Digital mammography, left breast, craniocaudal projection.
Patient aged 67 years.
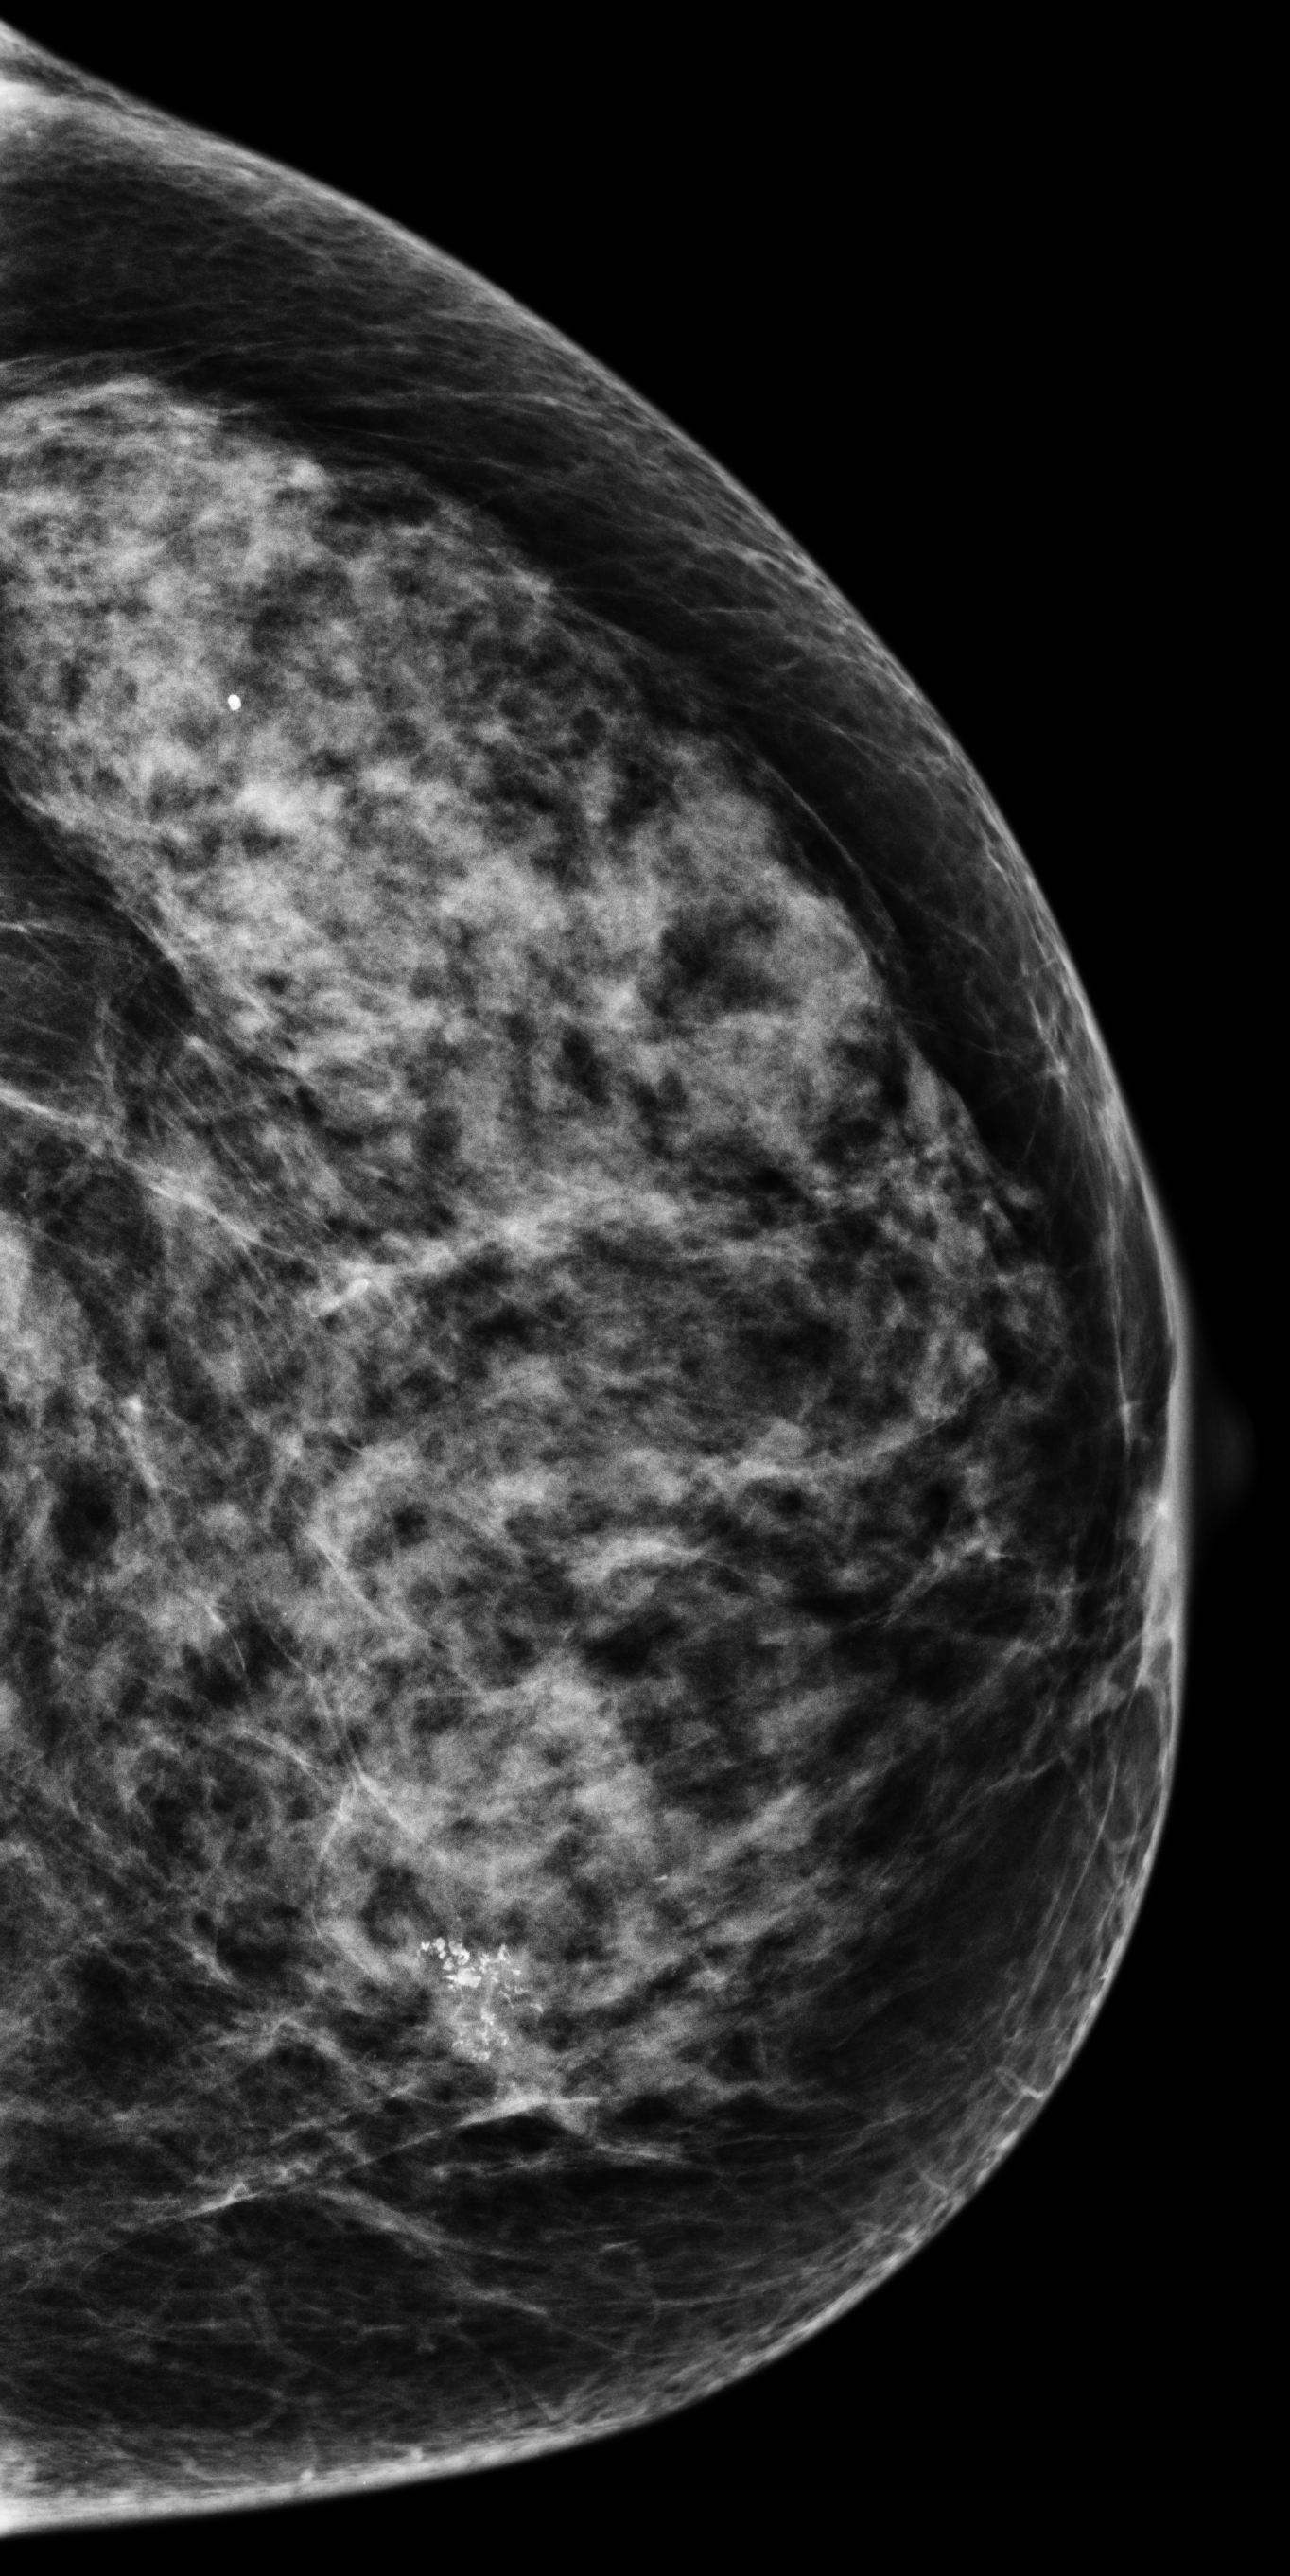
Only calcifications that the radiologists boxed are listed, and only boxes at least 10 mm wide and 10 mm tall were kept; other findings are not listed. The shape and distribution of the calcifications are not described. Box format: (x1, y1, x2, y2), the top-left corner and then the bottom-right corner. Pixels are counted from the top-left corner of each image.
Marked in image 1: microcalcifications, at (399, 1919, 560, 2101).
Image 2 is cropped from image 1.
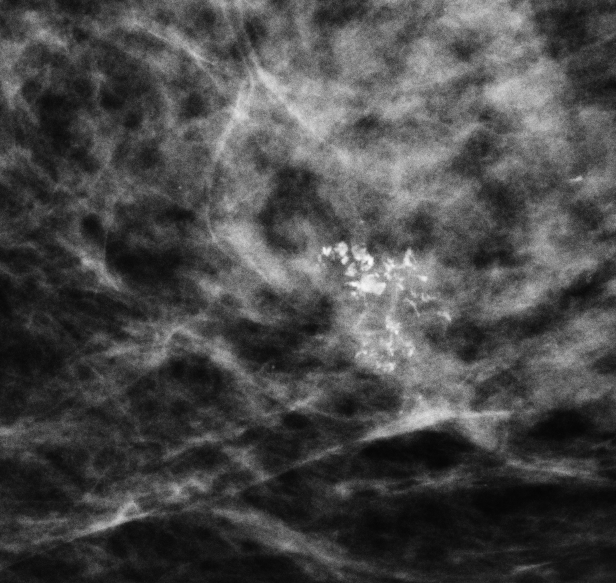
Within this crop (image 2) the box around the marked calcifications lies at (299, 222, 469, 415).